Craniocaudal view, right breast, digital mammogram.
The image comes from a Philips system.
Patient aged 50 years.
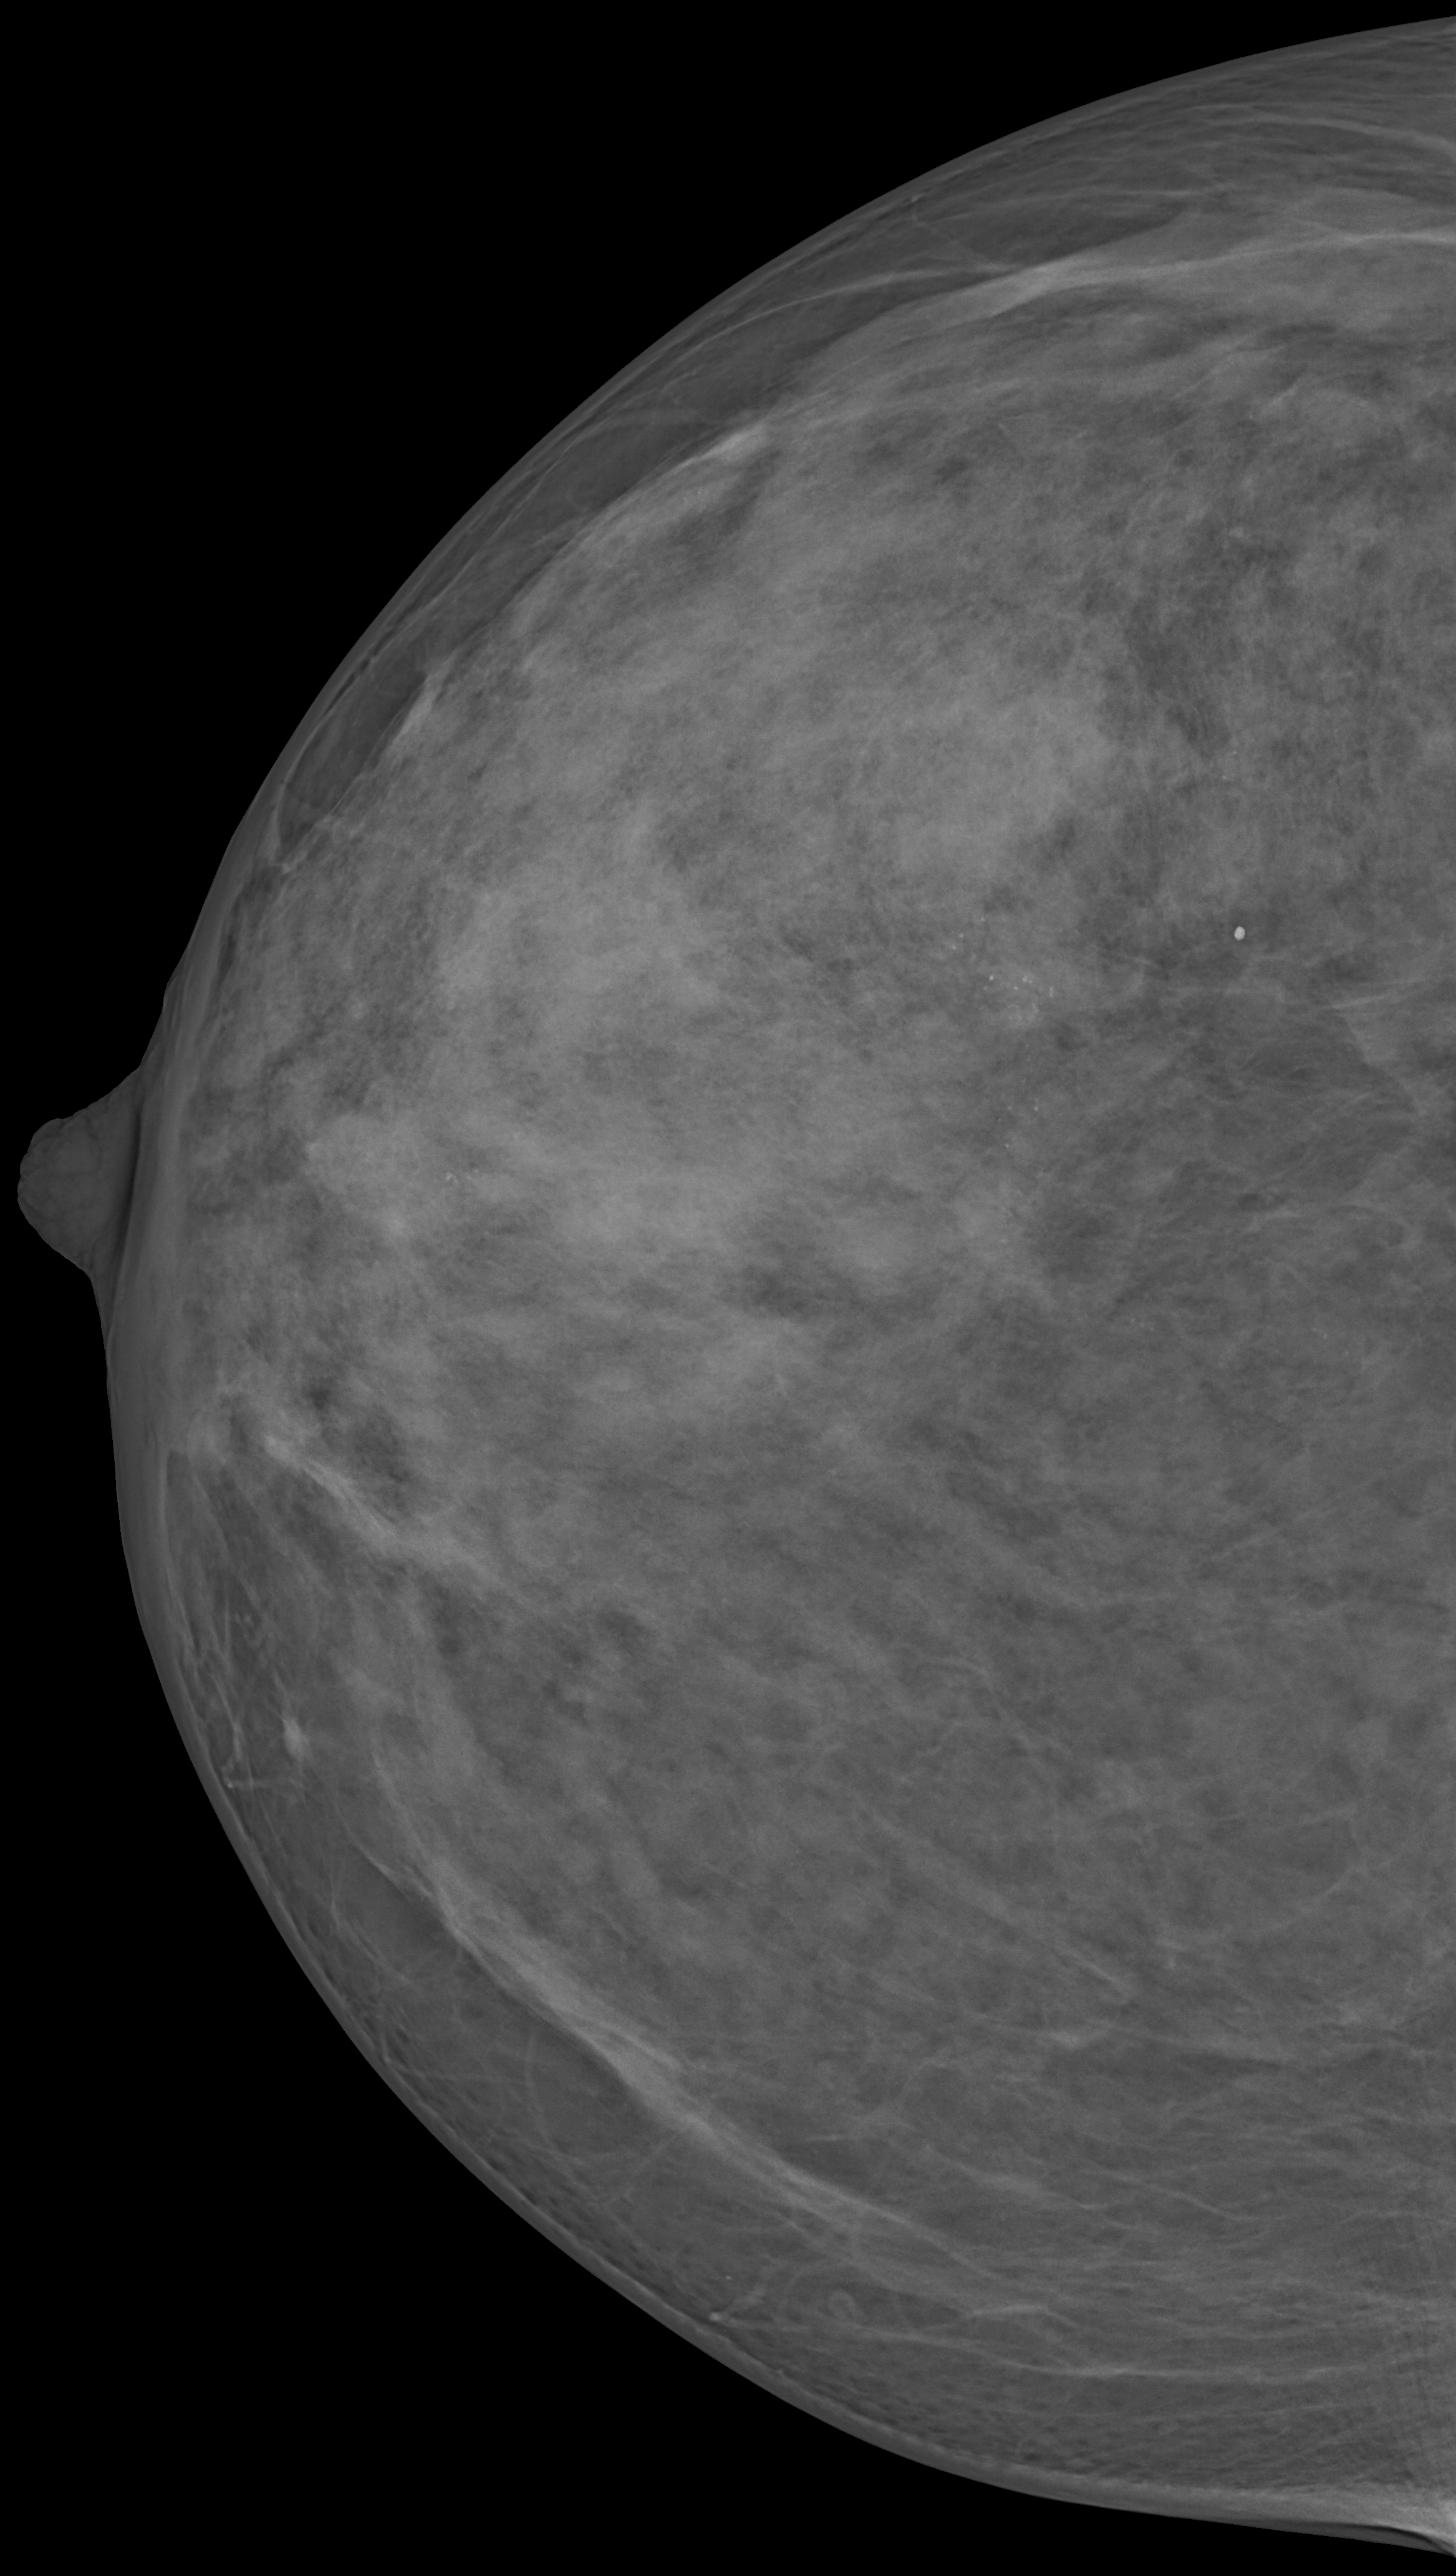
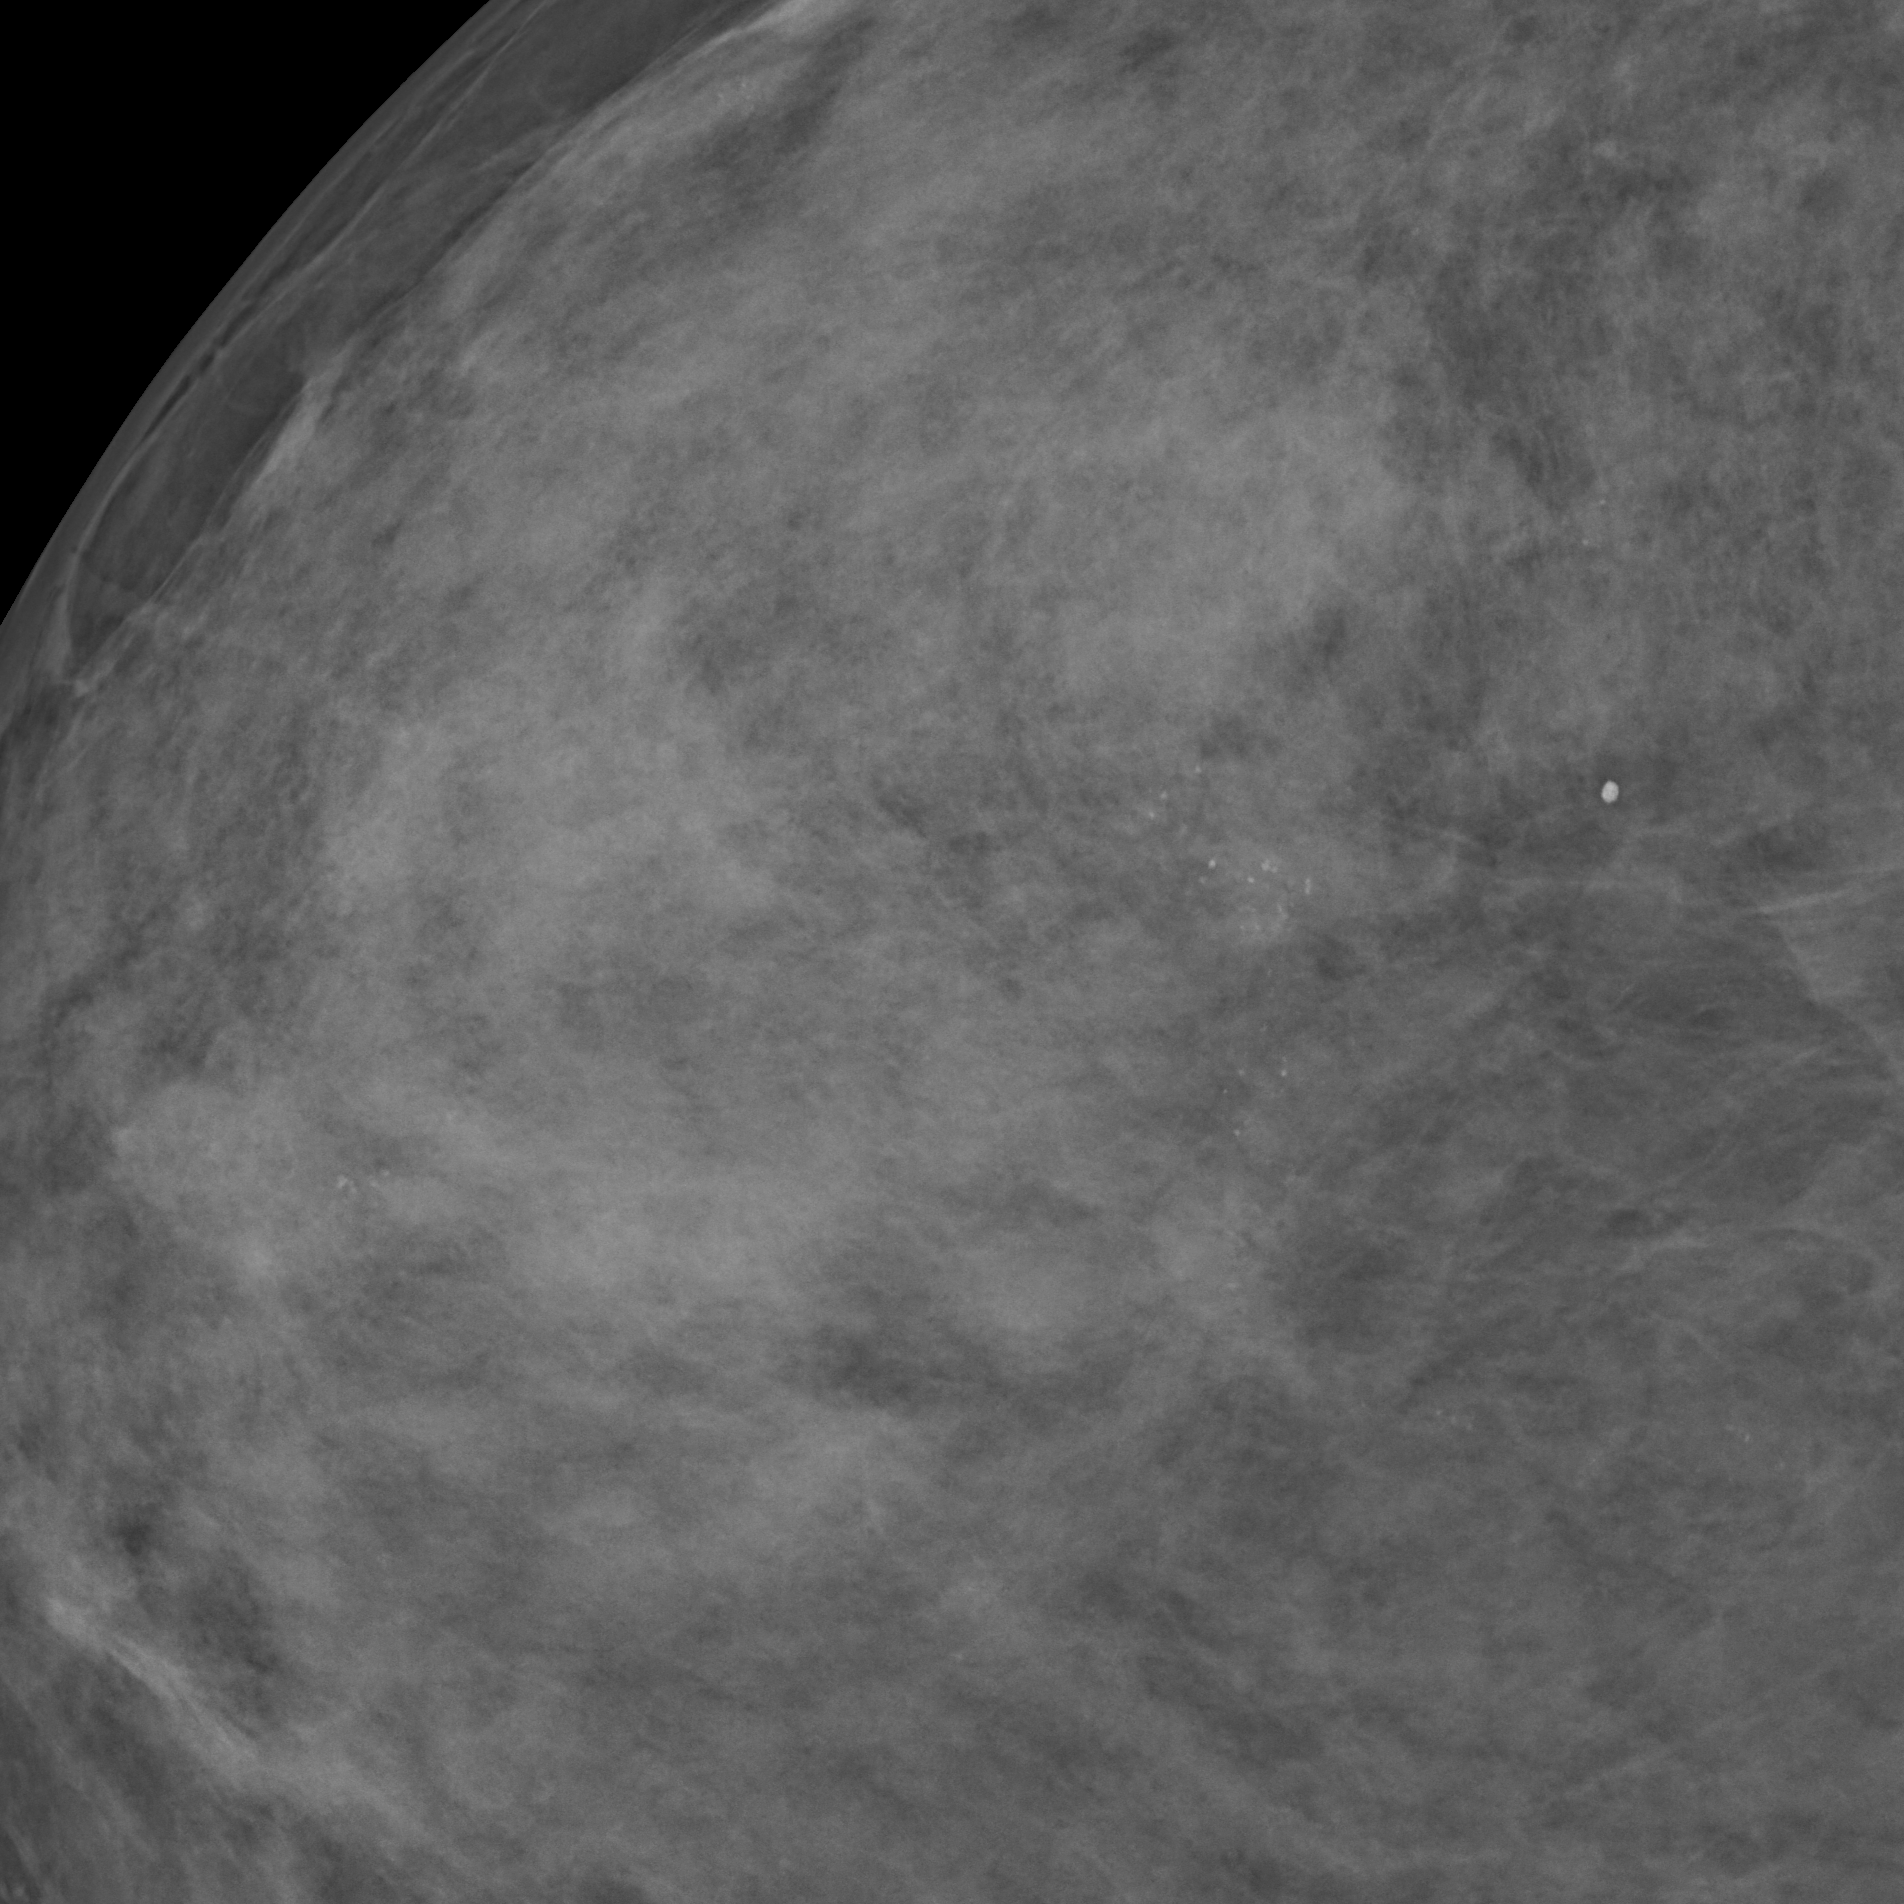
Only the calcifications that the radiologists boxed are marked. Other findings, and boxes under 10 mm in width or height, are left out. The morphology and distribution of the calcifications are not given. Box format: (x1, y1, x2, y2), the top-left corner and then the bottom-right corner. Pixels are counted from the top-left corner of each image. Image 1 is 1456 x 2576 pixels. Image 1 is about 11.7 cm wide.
Marked in image 1: microcalcifications, at (412, 883, 1063, 1286).
Size of the box: about 52 x 32 mm (width x height).
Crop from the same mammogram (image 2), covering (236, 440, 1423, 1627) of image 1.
Within this crop (image 2) the box around the marked calcifications lies at (282, 711, 1326, 1357).